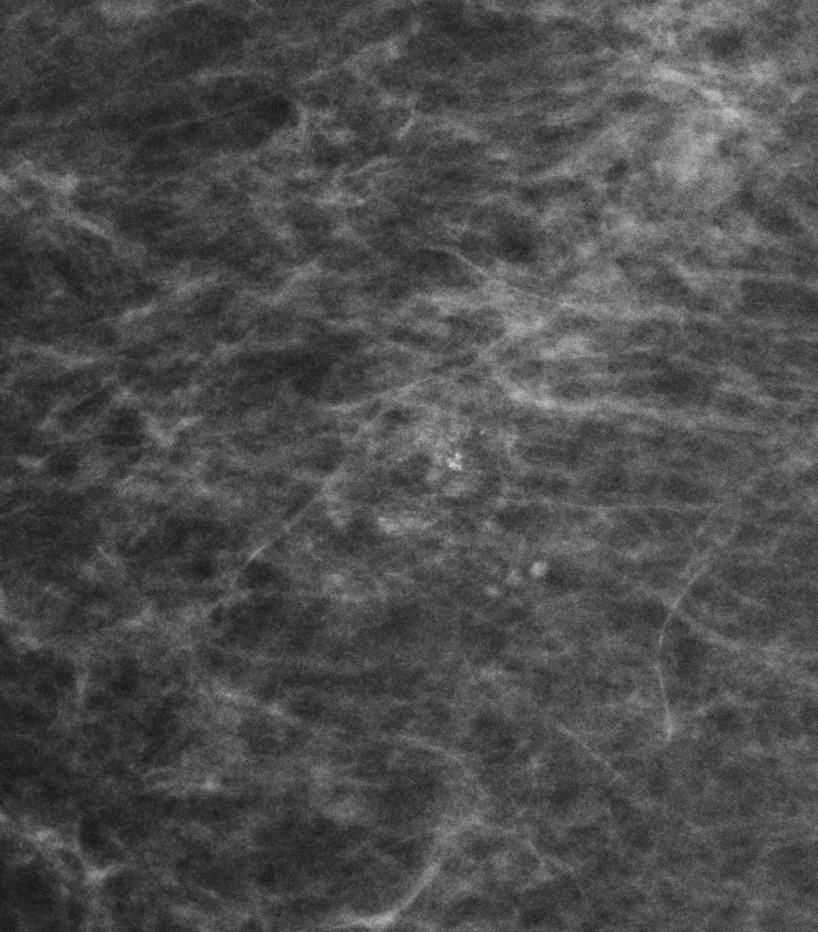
Close-up crop from a mammogram.
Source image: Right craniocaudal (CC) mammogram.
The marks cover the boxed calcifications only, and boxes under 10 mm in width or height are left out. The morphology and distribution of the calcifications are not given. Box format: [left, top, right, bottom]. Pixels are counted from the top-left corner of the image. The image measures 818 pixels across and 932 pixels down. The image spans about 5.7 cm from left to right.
The radiologists marked microcalcifications: [358, 390, 532, 580].
The box measures about 12 x 13 mm (width x height).